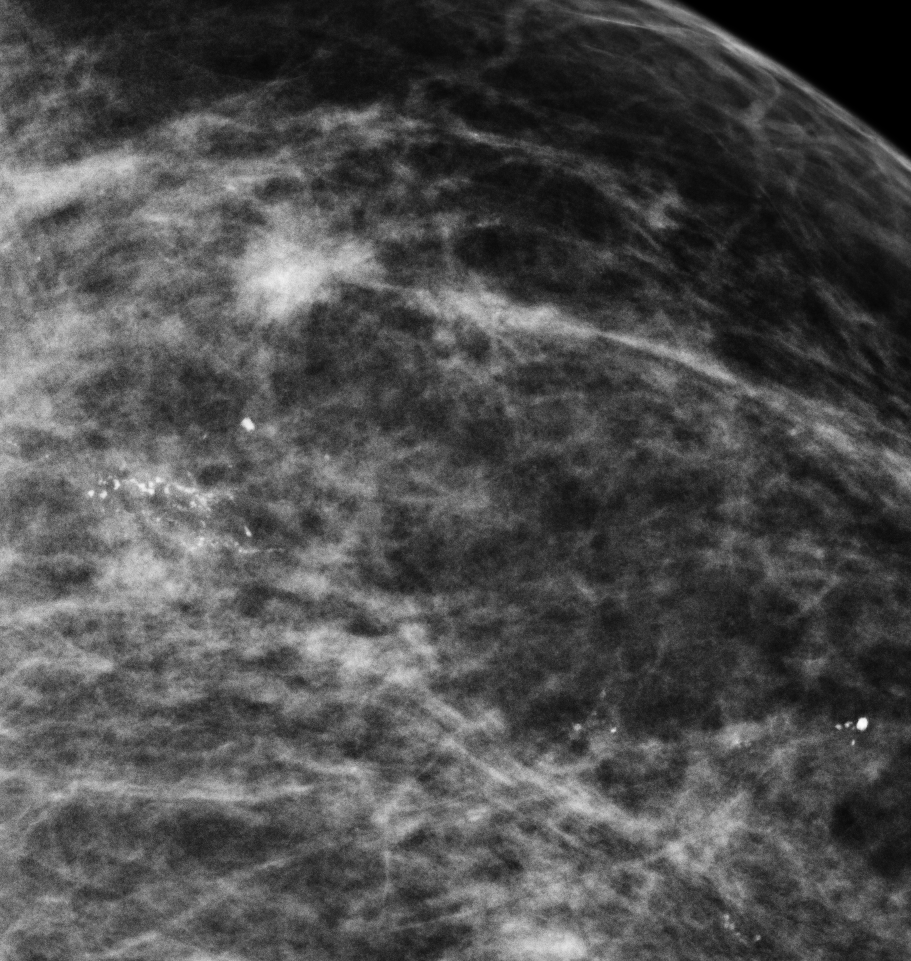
This image is cropped from a mammogram.
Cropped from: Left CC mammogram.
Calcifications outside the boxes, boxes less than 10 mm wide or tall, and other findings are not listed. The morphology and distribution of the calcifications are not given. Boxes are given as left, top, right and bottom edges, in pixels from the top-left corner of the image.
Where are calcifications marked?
The radiologists marked microcalcifications: (left=67, top=401, right=290, bottom=613) and (left=538, top=664, right=854, bottom=951).